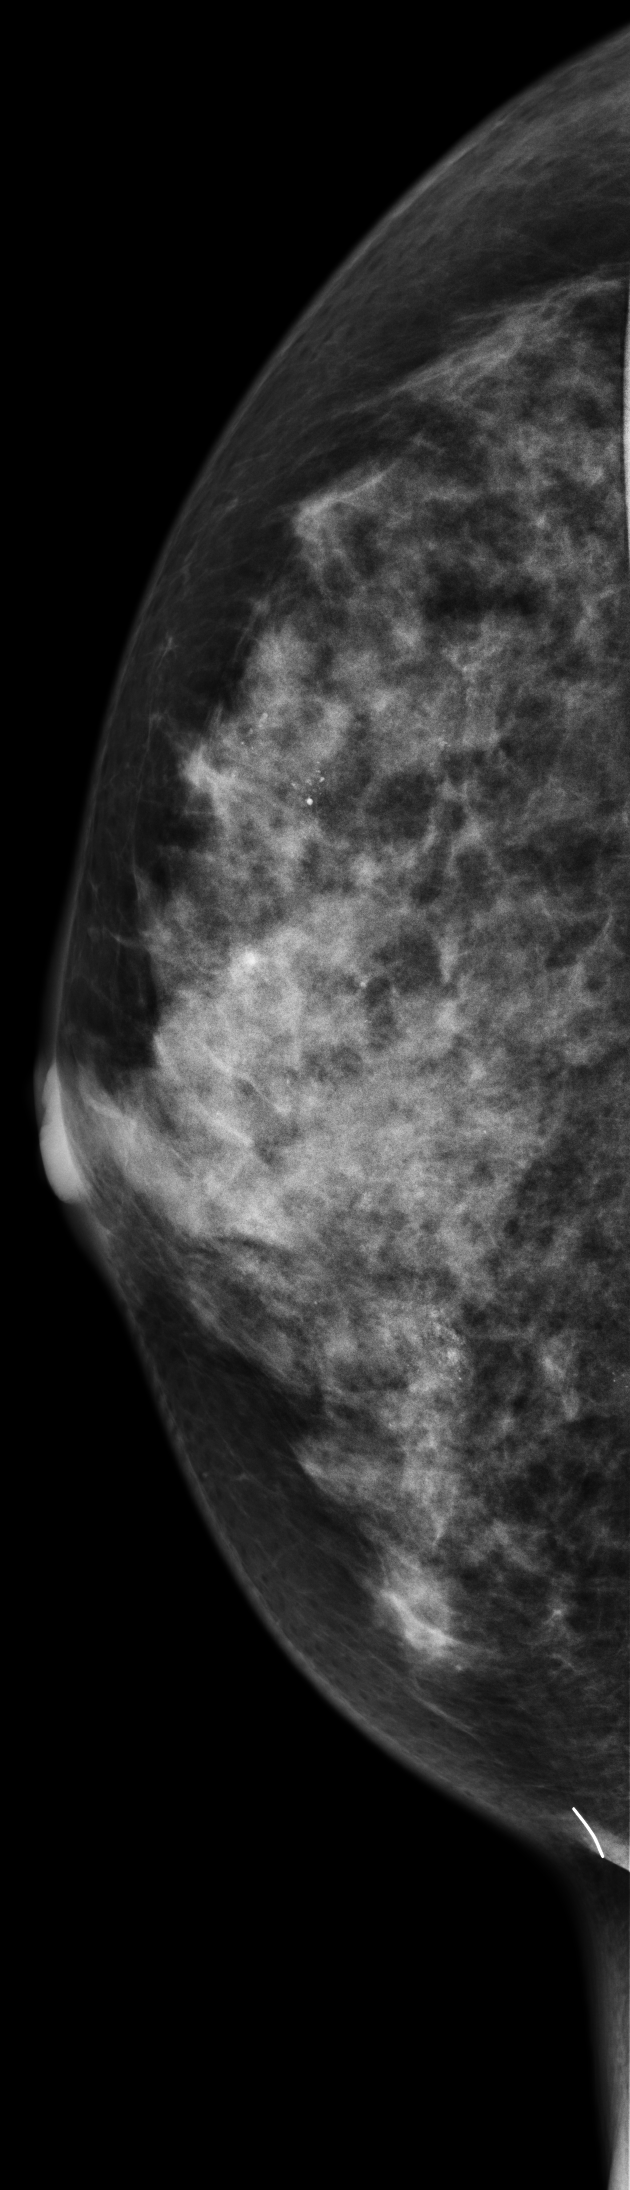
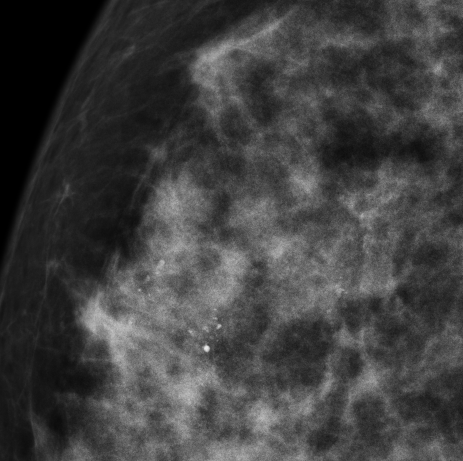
Examination: mammography. Right breast, craniocaudal (CC) view.
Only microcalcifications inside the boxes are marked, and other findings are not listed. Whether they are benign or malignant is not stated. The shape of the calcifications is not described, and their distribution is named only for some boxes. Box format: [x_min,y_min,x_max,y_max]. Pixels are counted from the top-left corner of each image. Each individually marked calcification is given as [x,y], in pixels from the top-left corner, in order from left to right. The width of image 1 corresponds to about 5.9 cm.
Microcalcifications are marked in image 1 (one box): [183,667,519,852].
Size of the box: about 32 x 17 mm (width x height).
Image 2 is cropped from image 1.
In image 2, the box around the marked calcifications lies at [80,214,416,399].
Individual microcalcifications marked in image 2 (15): [139,290], [148,278], [149,295], [162,262], [190,331], [205,327], [206,348], [211,337], [214,309], [215,318], [217,340], [219,326], [329,310], [339,290], [340,277].